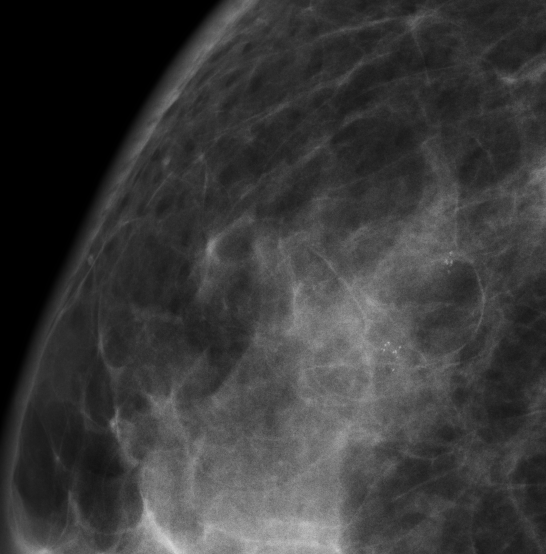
Cropped detail of a digital mammogram.
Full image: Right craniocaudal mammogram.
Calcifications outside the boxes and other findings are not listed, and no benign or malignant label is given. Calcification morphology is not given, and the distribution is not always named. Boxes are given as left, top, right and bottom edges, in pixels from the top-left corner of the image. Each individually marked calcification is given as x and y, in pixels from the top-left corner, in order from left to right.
Marked: microcalcifications, at {"left": 352, "top": 238, "right": 486, "bottom": 386}.
11 individual microcalcifications are marked: {"x": 384, "y": 350}, {"x": 385, "y": 345}, {"x": 388, "y": 342}, {"x": 393, "y": 369}, {"x": 395, "y": 351}, {"x": 397, "y": 357}, {"x": 399, "y": 347}, {"x": 446, "y": 261}, {"x": 449, "y": 272}, {"x": 451, "y": 252}, {"x": 451, "y": 262}.